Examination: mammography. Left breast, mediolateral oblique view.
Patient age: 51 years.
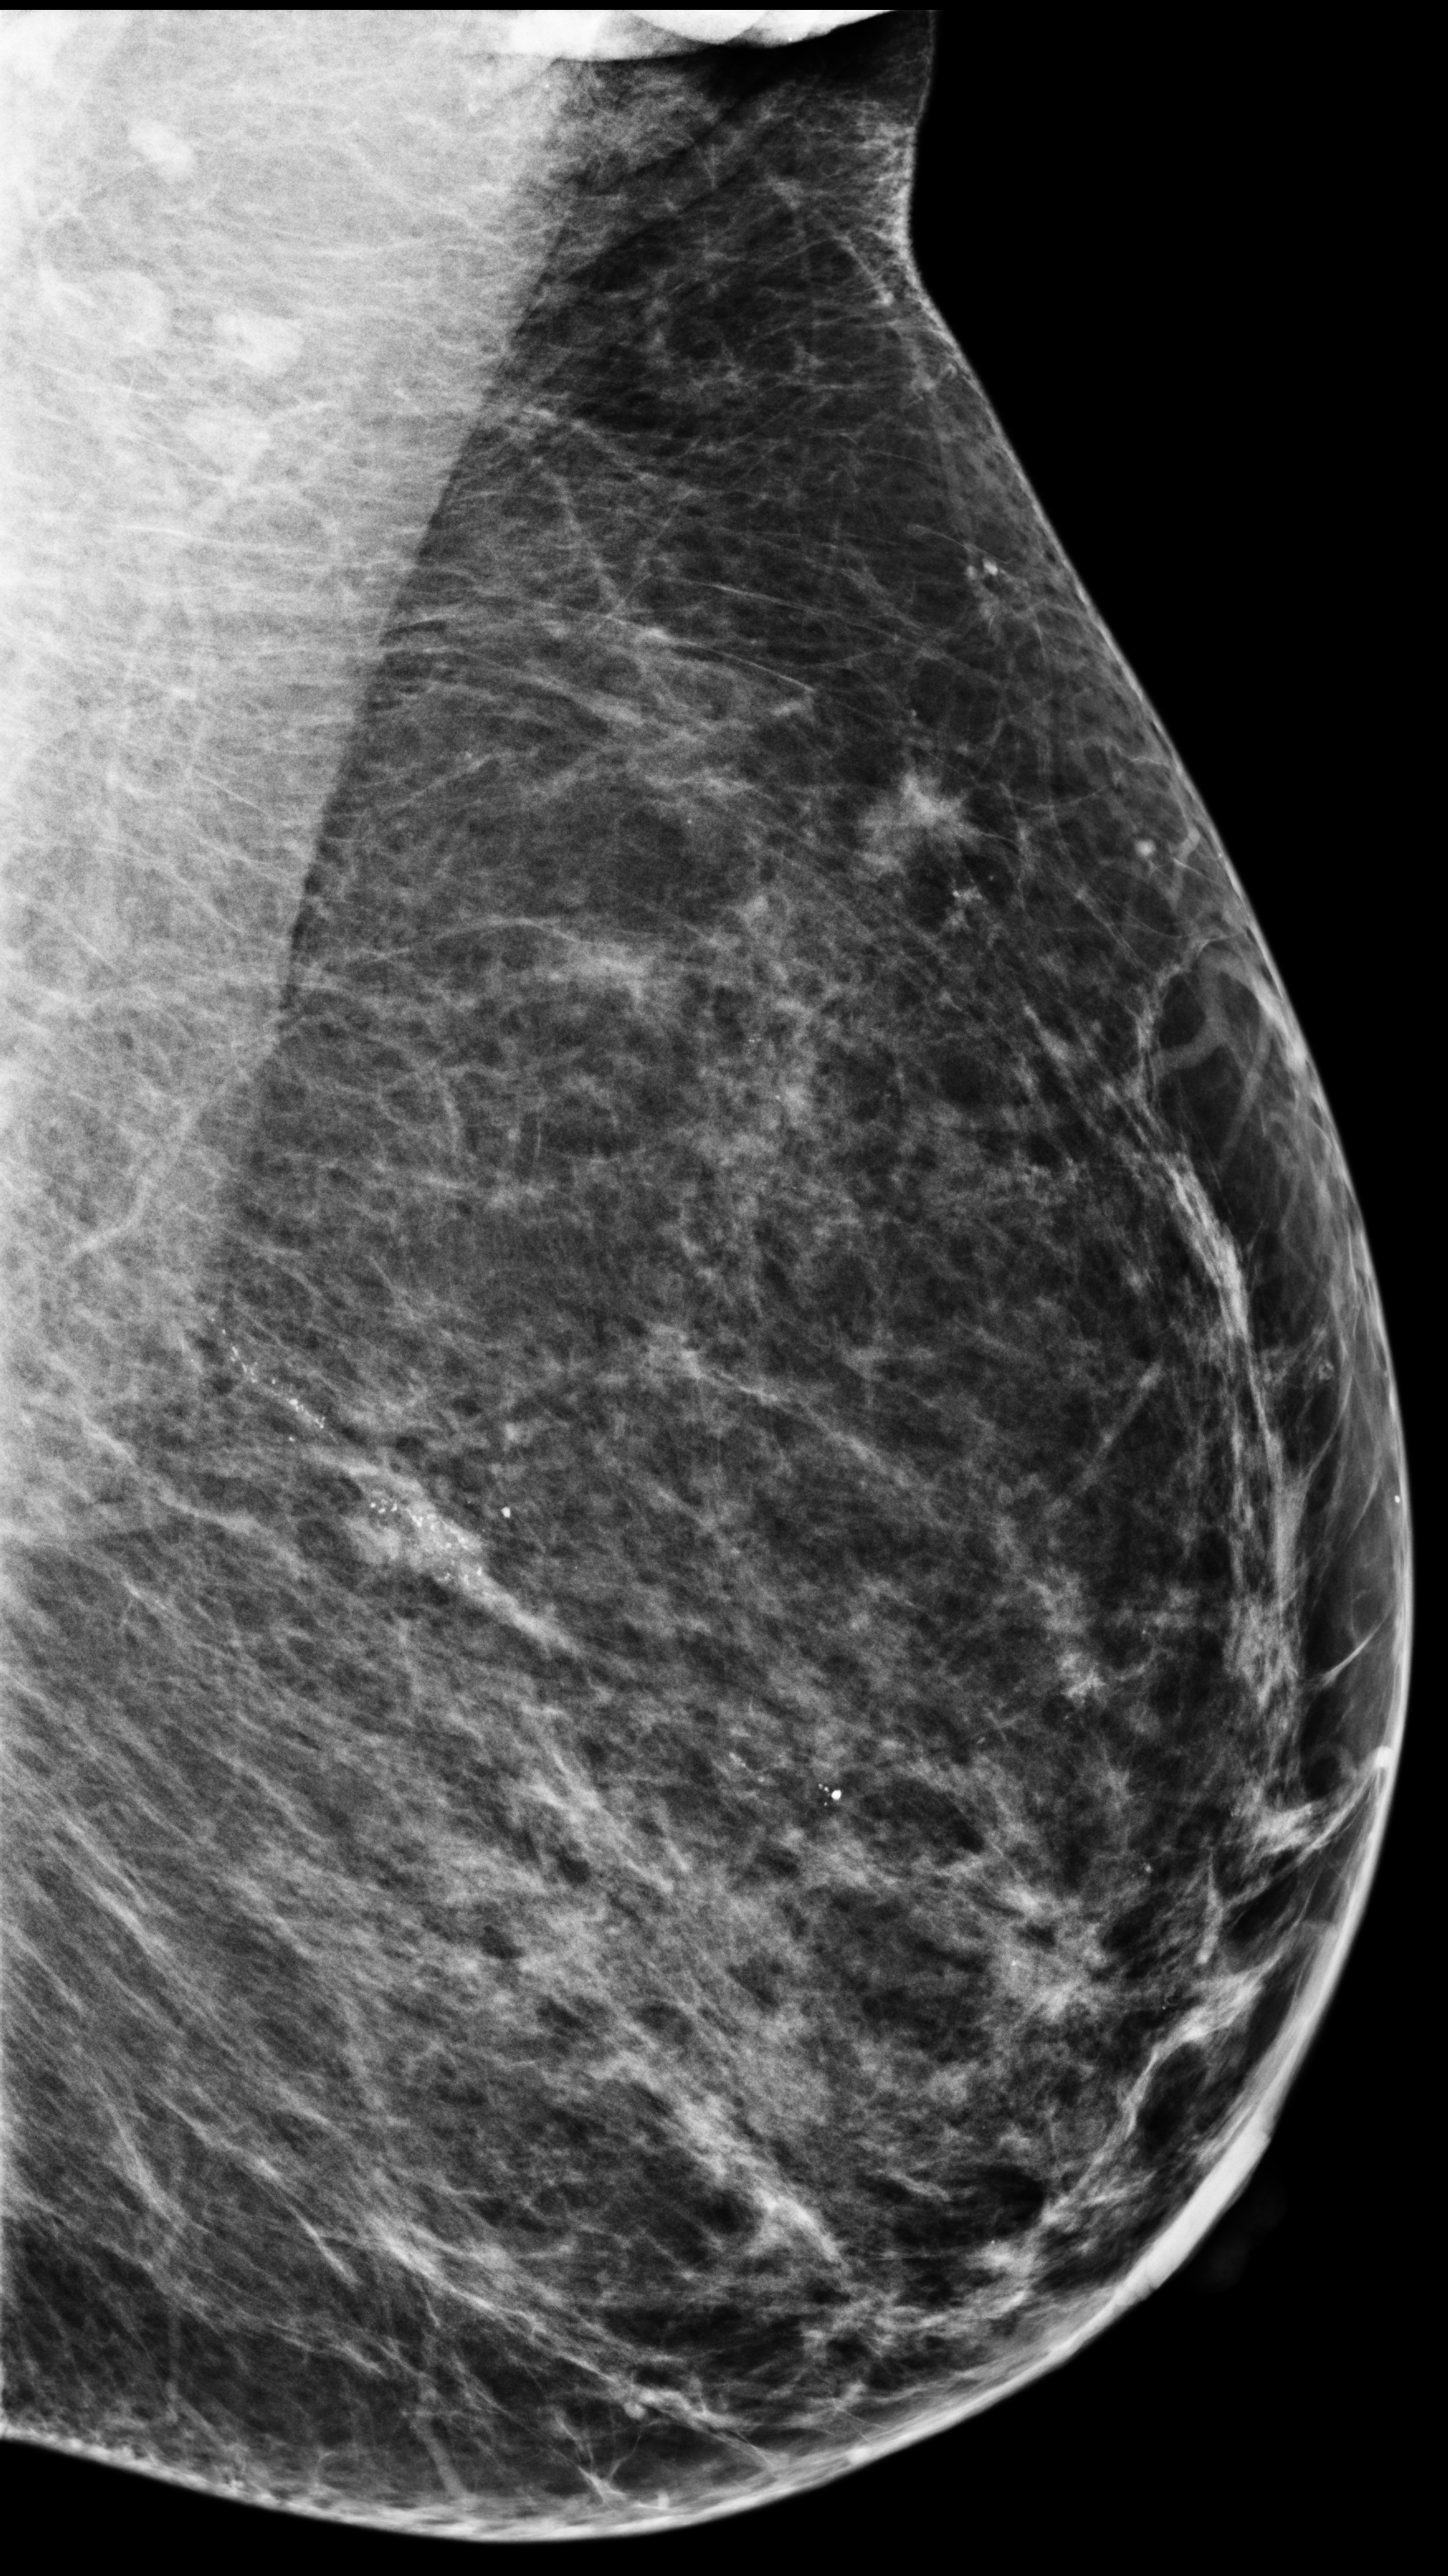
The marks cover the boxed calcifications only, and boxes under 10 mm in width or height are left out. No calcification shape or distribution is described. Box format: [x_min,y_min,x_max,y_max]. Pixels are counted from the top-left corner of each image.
Marked microcalcifications in image 1: [148,1287,566,1658]; [698,1677,941,1850]
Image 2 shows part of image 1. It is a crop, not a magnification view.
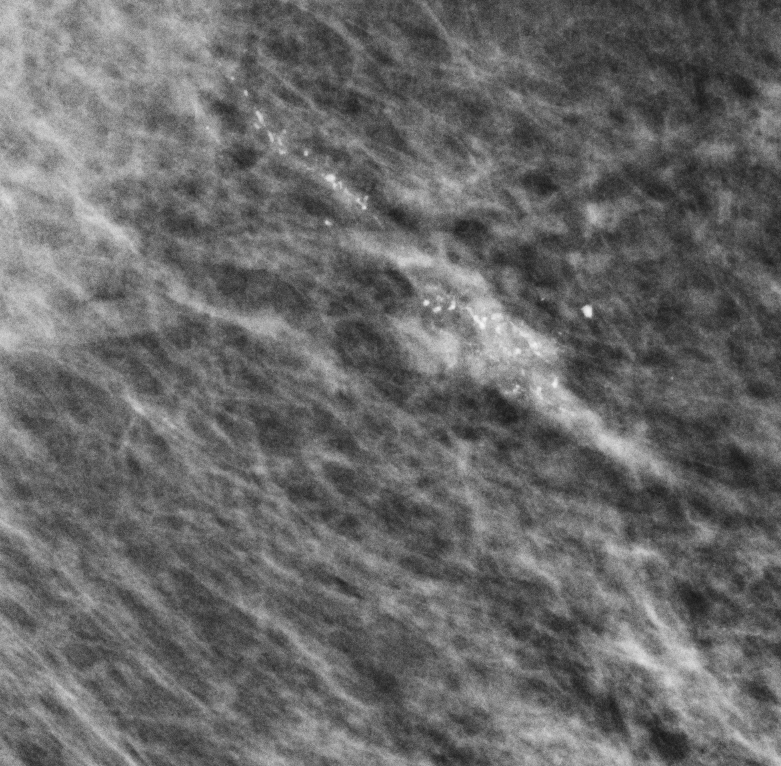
Marked microcalcifications in image 2: [154,39,660,488]
Image 2 contains the first of the boxes listed for image 1.
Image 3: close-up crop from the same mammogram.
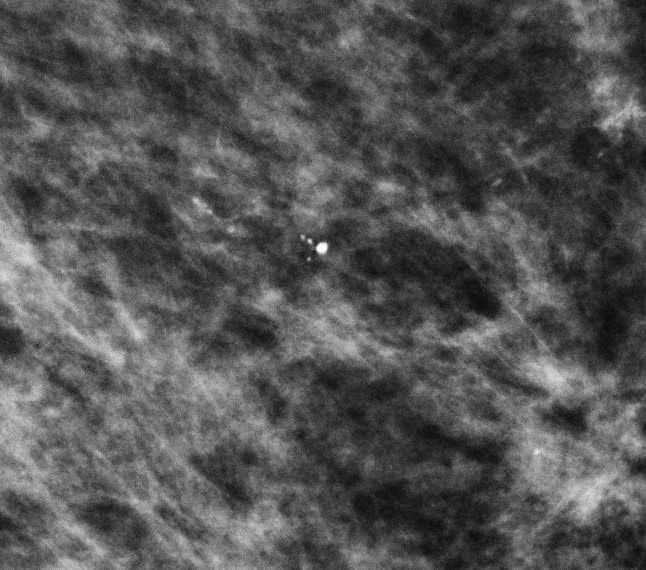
Marked microcalcifications in image 3: [154,105,448,315]
Image 3 contains the second of the boxes listed for image 1.